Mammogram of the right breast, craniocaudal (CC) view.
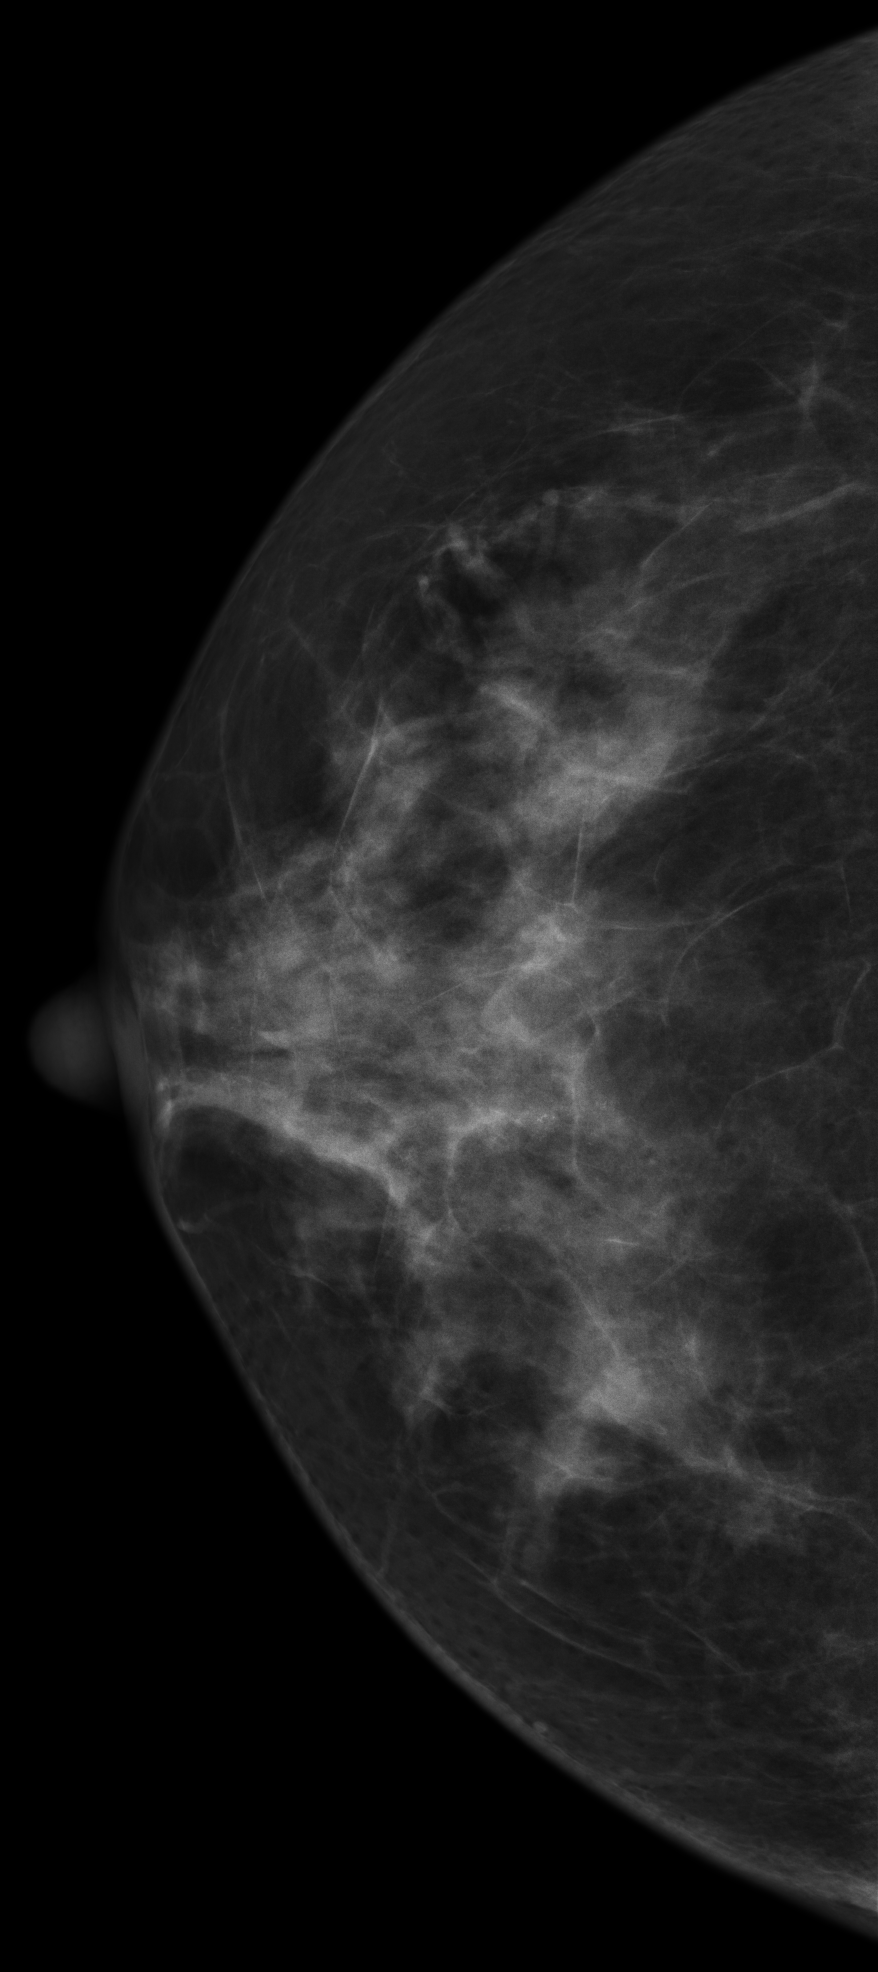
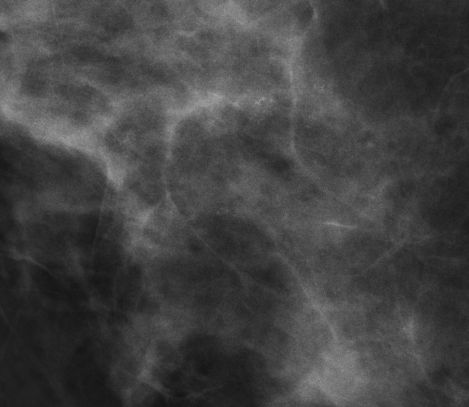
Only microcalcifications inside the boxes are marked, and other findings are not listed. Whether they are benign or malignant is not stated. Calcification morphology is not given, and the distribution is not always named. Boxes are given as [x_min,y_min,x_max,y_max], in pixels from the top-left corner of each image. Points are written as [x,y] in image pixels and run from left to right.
Microcalcifications are marked in image 1 (one box): [485,1075,594,1153].
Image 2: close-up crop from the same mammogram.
Microcalcifications are marked in image 2 (one box): [203,58,312,136].
4 individual microcalcifications are marked in image 2: [257,102], [263,98], [271,100], [307,126].